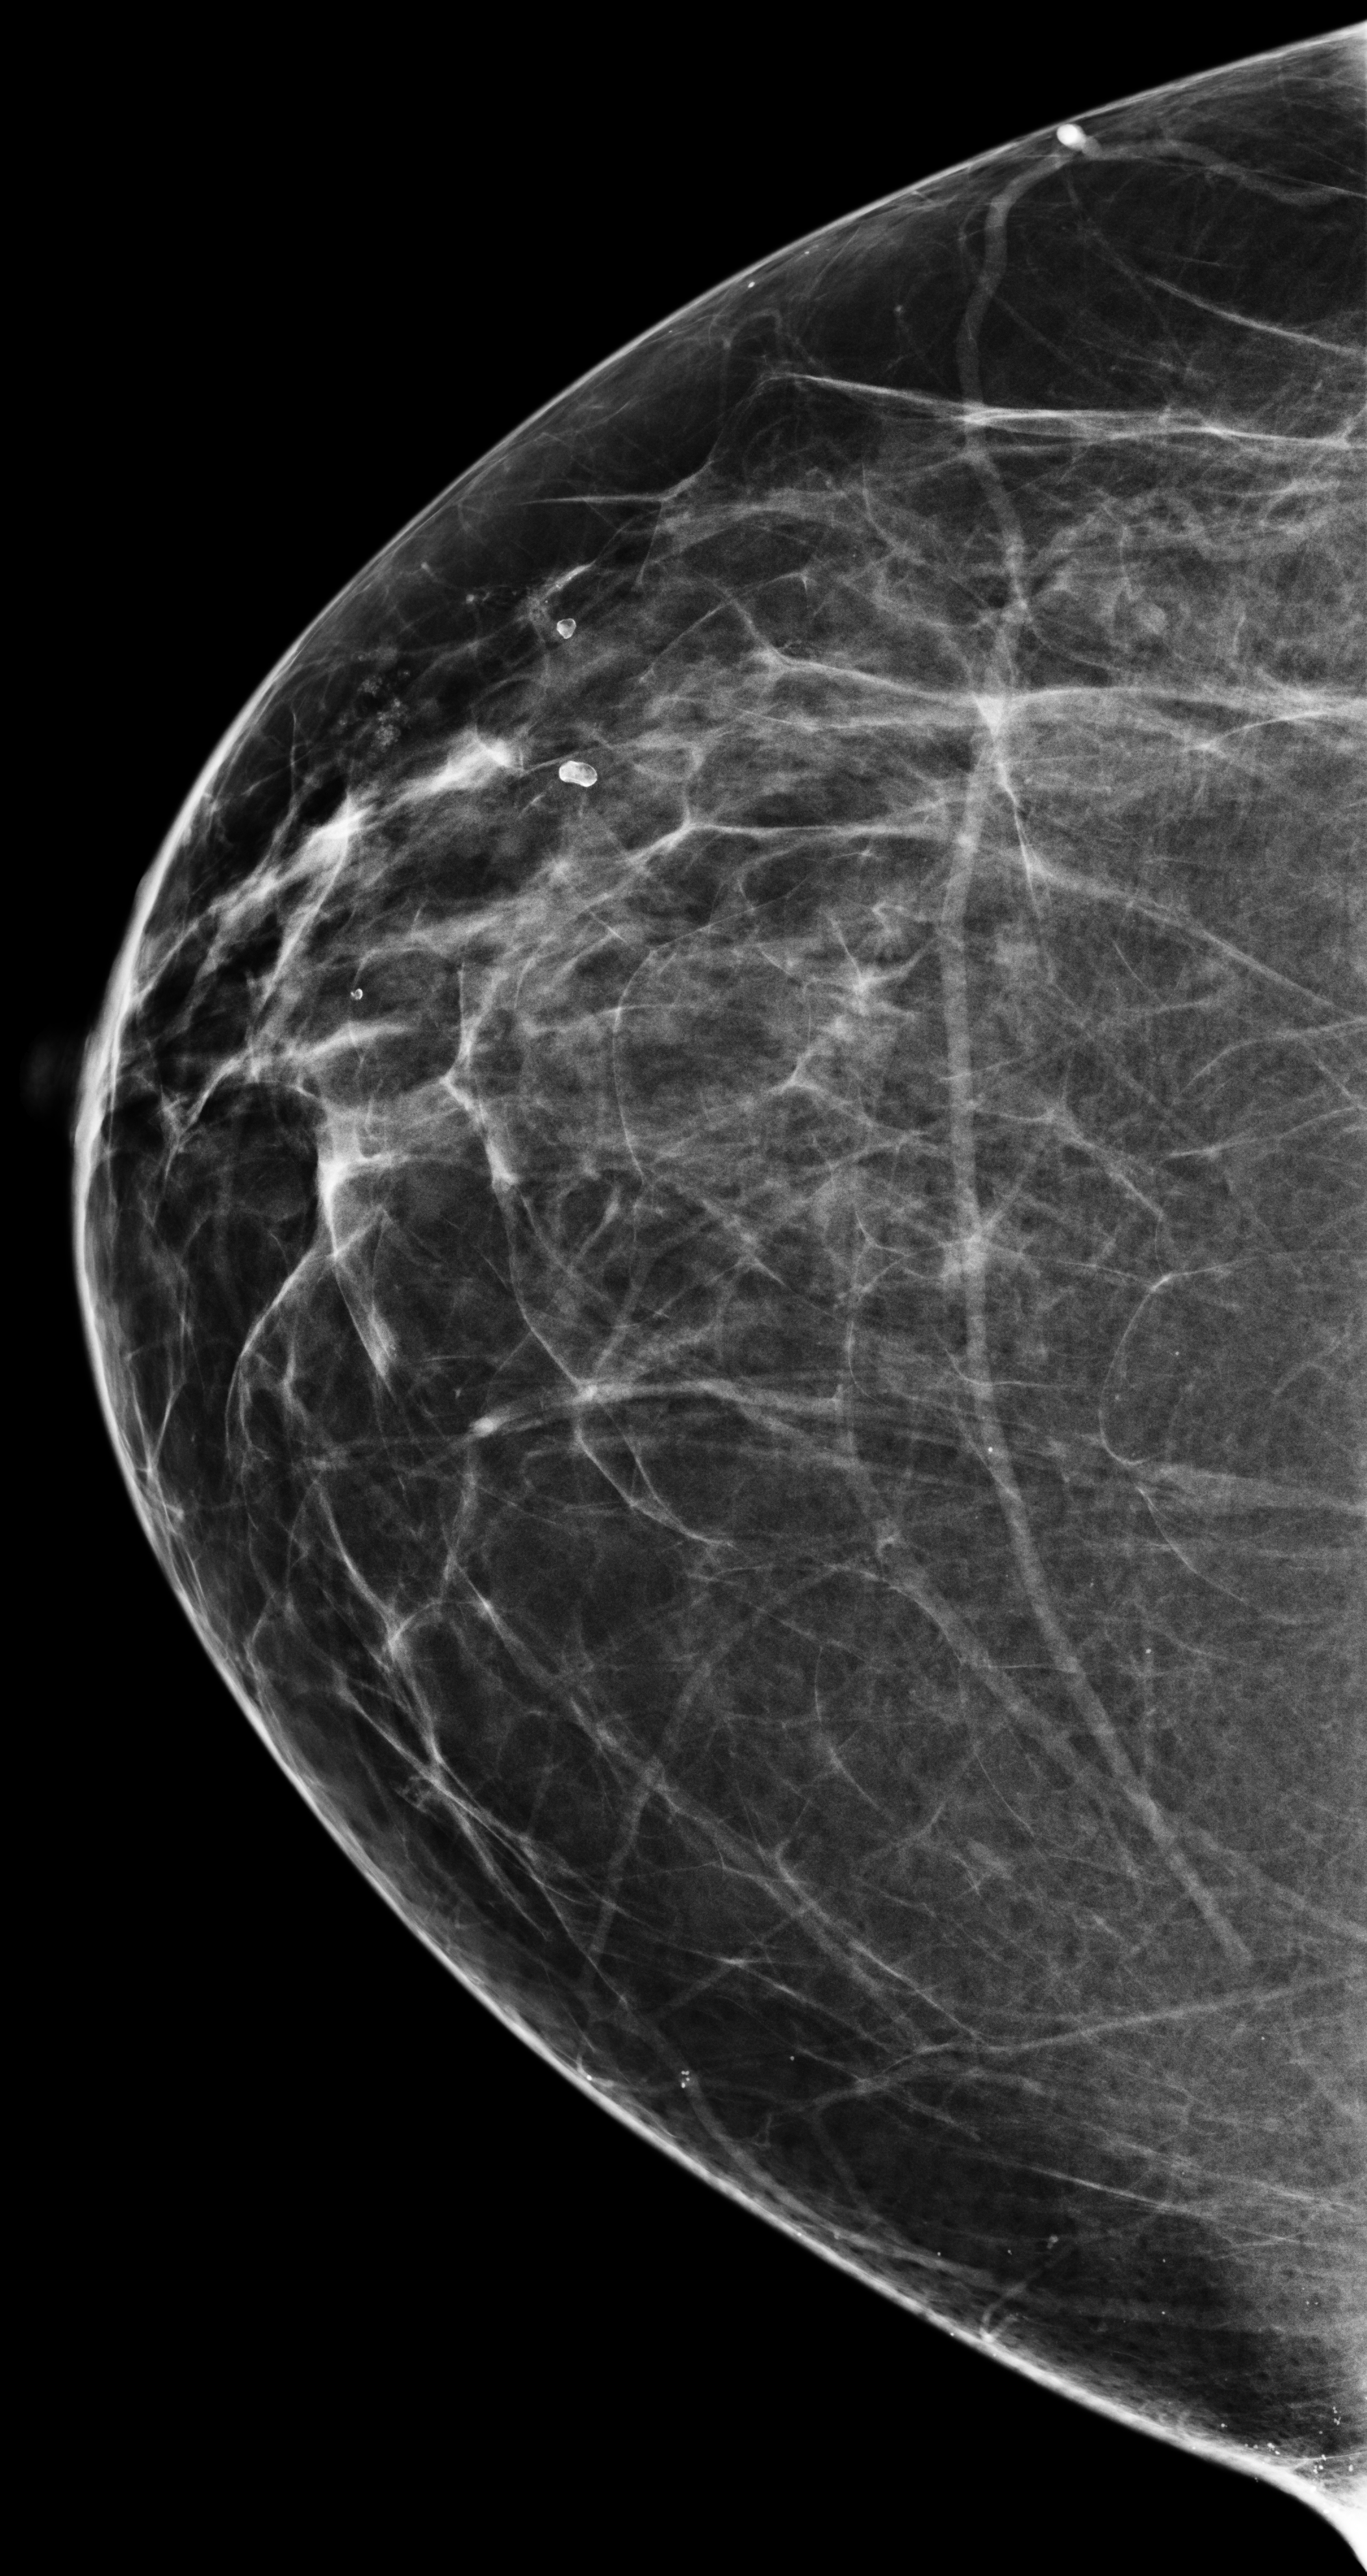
Digital mammography, right breast, CC projection.
Acquired on a Hologic unit.
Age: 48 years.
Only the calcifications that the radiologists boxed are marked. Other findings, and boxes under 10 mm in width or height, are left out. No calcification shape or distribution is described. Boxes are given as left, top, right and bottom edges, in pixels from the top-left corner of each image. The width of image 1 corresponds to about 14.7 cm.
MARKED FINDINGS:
Calcifications are marked in image 1 (one box): (left=327, top=646, right=422, bottom=762).
Size of the box: about 10 x 12 mm (width x height).
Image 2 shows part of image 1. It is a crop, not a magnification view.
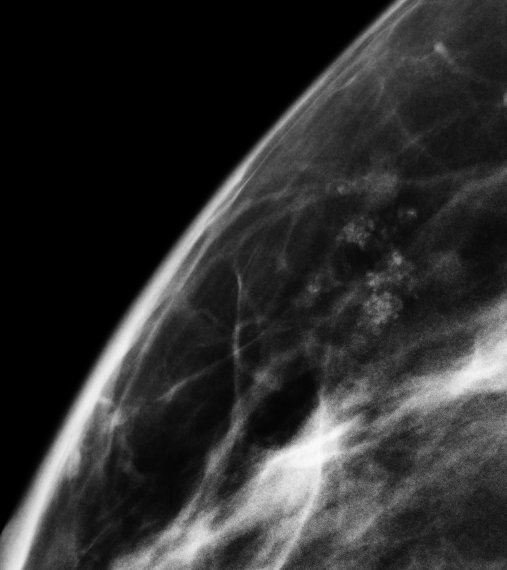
Within this crop (image 2) the box around the marked calcifications lies at (left=290, top=171, right=435, bottom=349).